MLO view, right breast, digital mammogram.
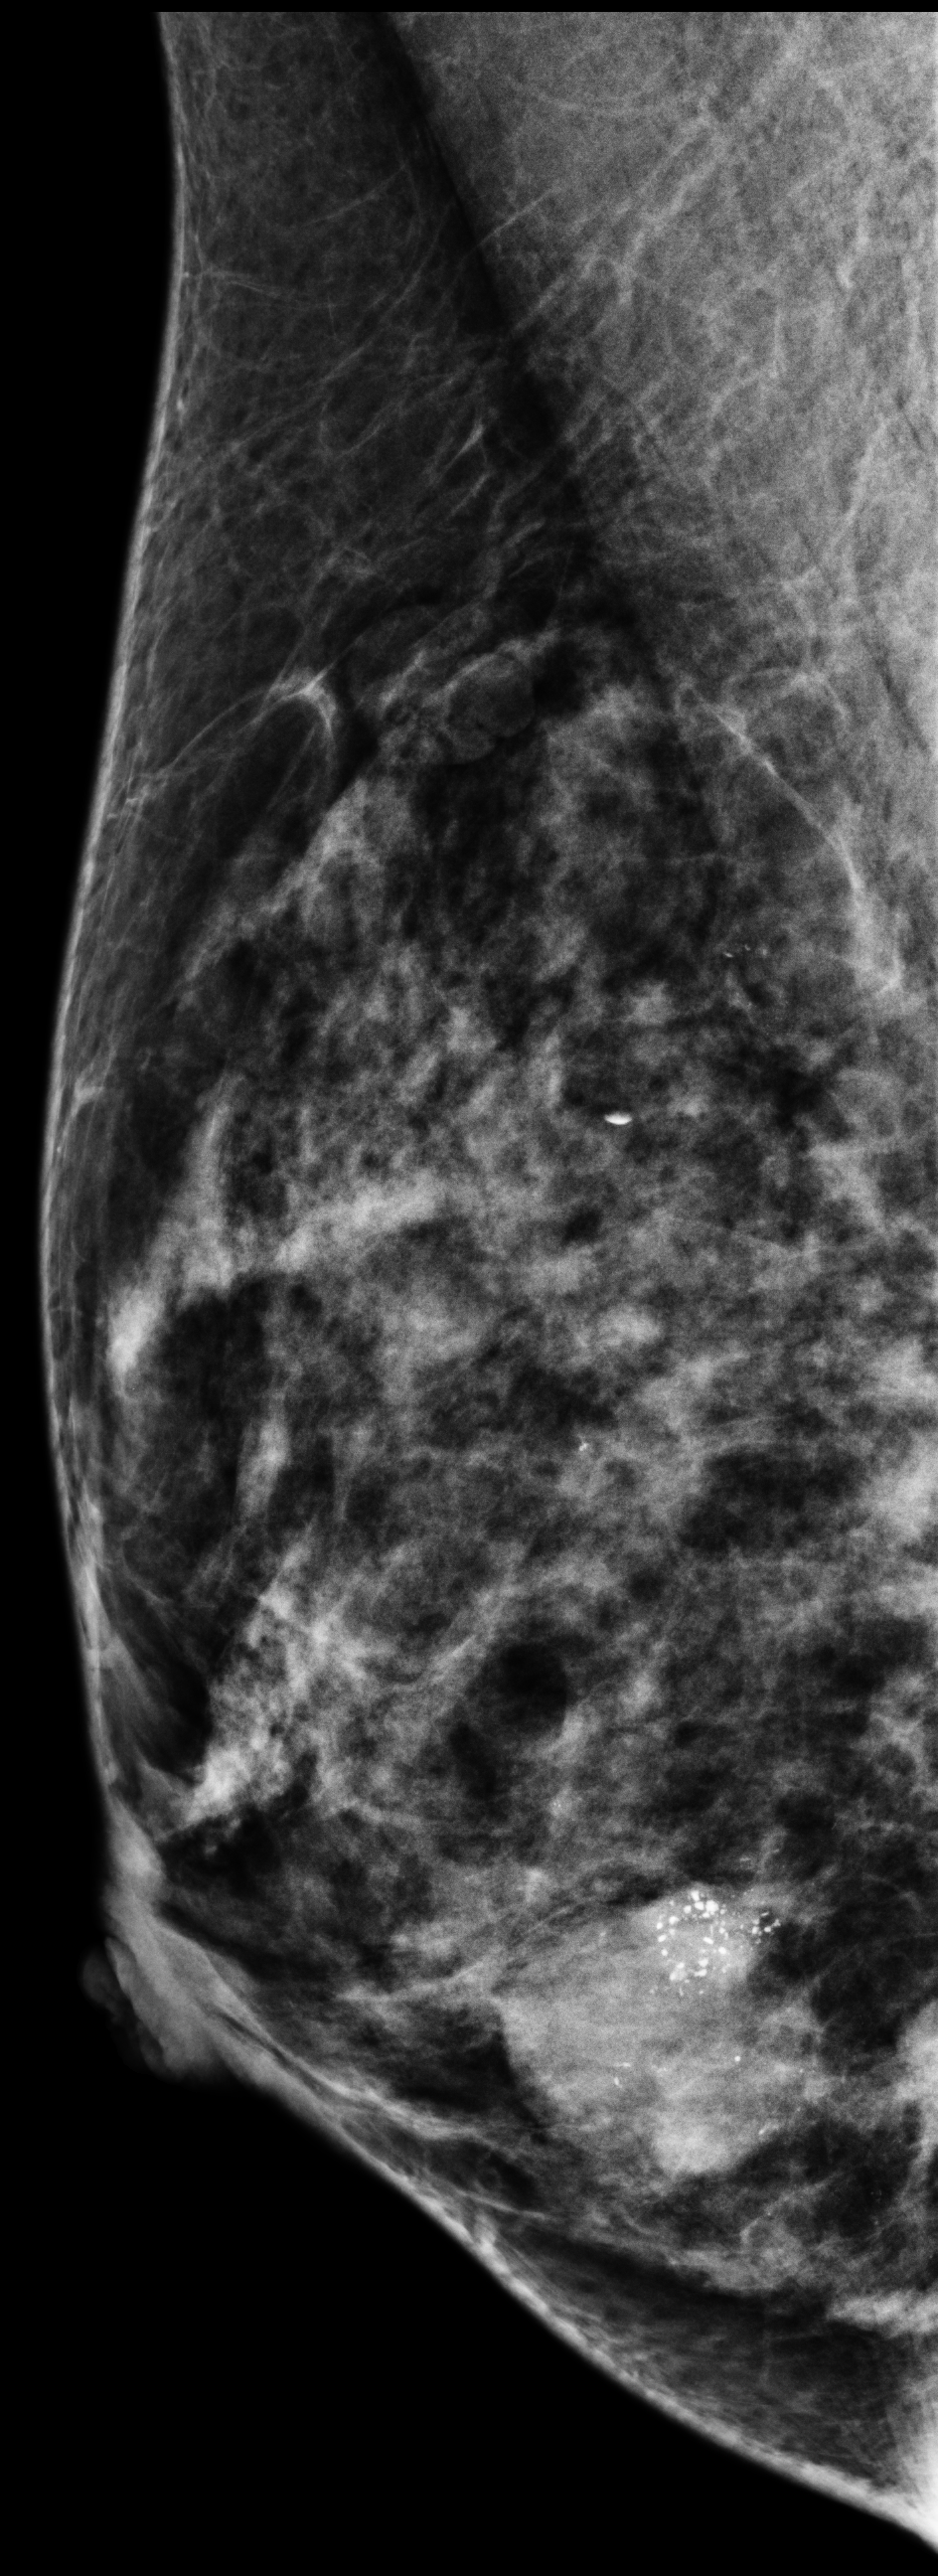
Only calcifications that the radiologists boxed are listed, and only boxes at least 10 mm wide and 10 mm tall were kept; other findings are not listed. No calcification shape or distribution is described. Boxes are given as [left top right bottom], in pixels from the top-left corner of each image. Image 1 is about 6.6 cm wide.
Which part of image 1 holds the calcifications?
In image 1, one box marks microcalcifications, at [493 1878 819 2197].
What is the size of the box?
The box measures about 23 x 22 mm (width x height).
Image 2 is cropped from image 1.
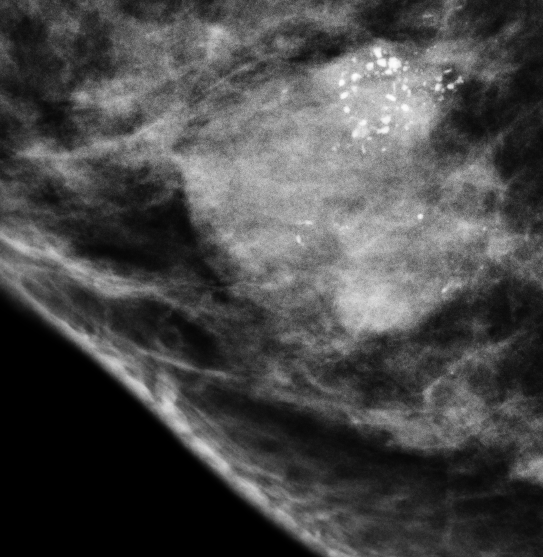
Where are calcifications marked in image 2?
The marked calcifications lie within [174 35 502 356] in image 2.